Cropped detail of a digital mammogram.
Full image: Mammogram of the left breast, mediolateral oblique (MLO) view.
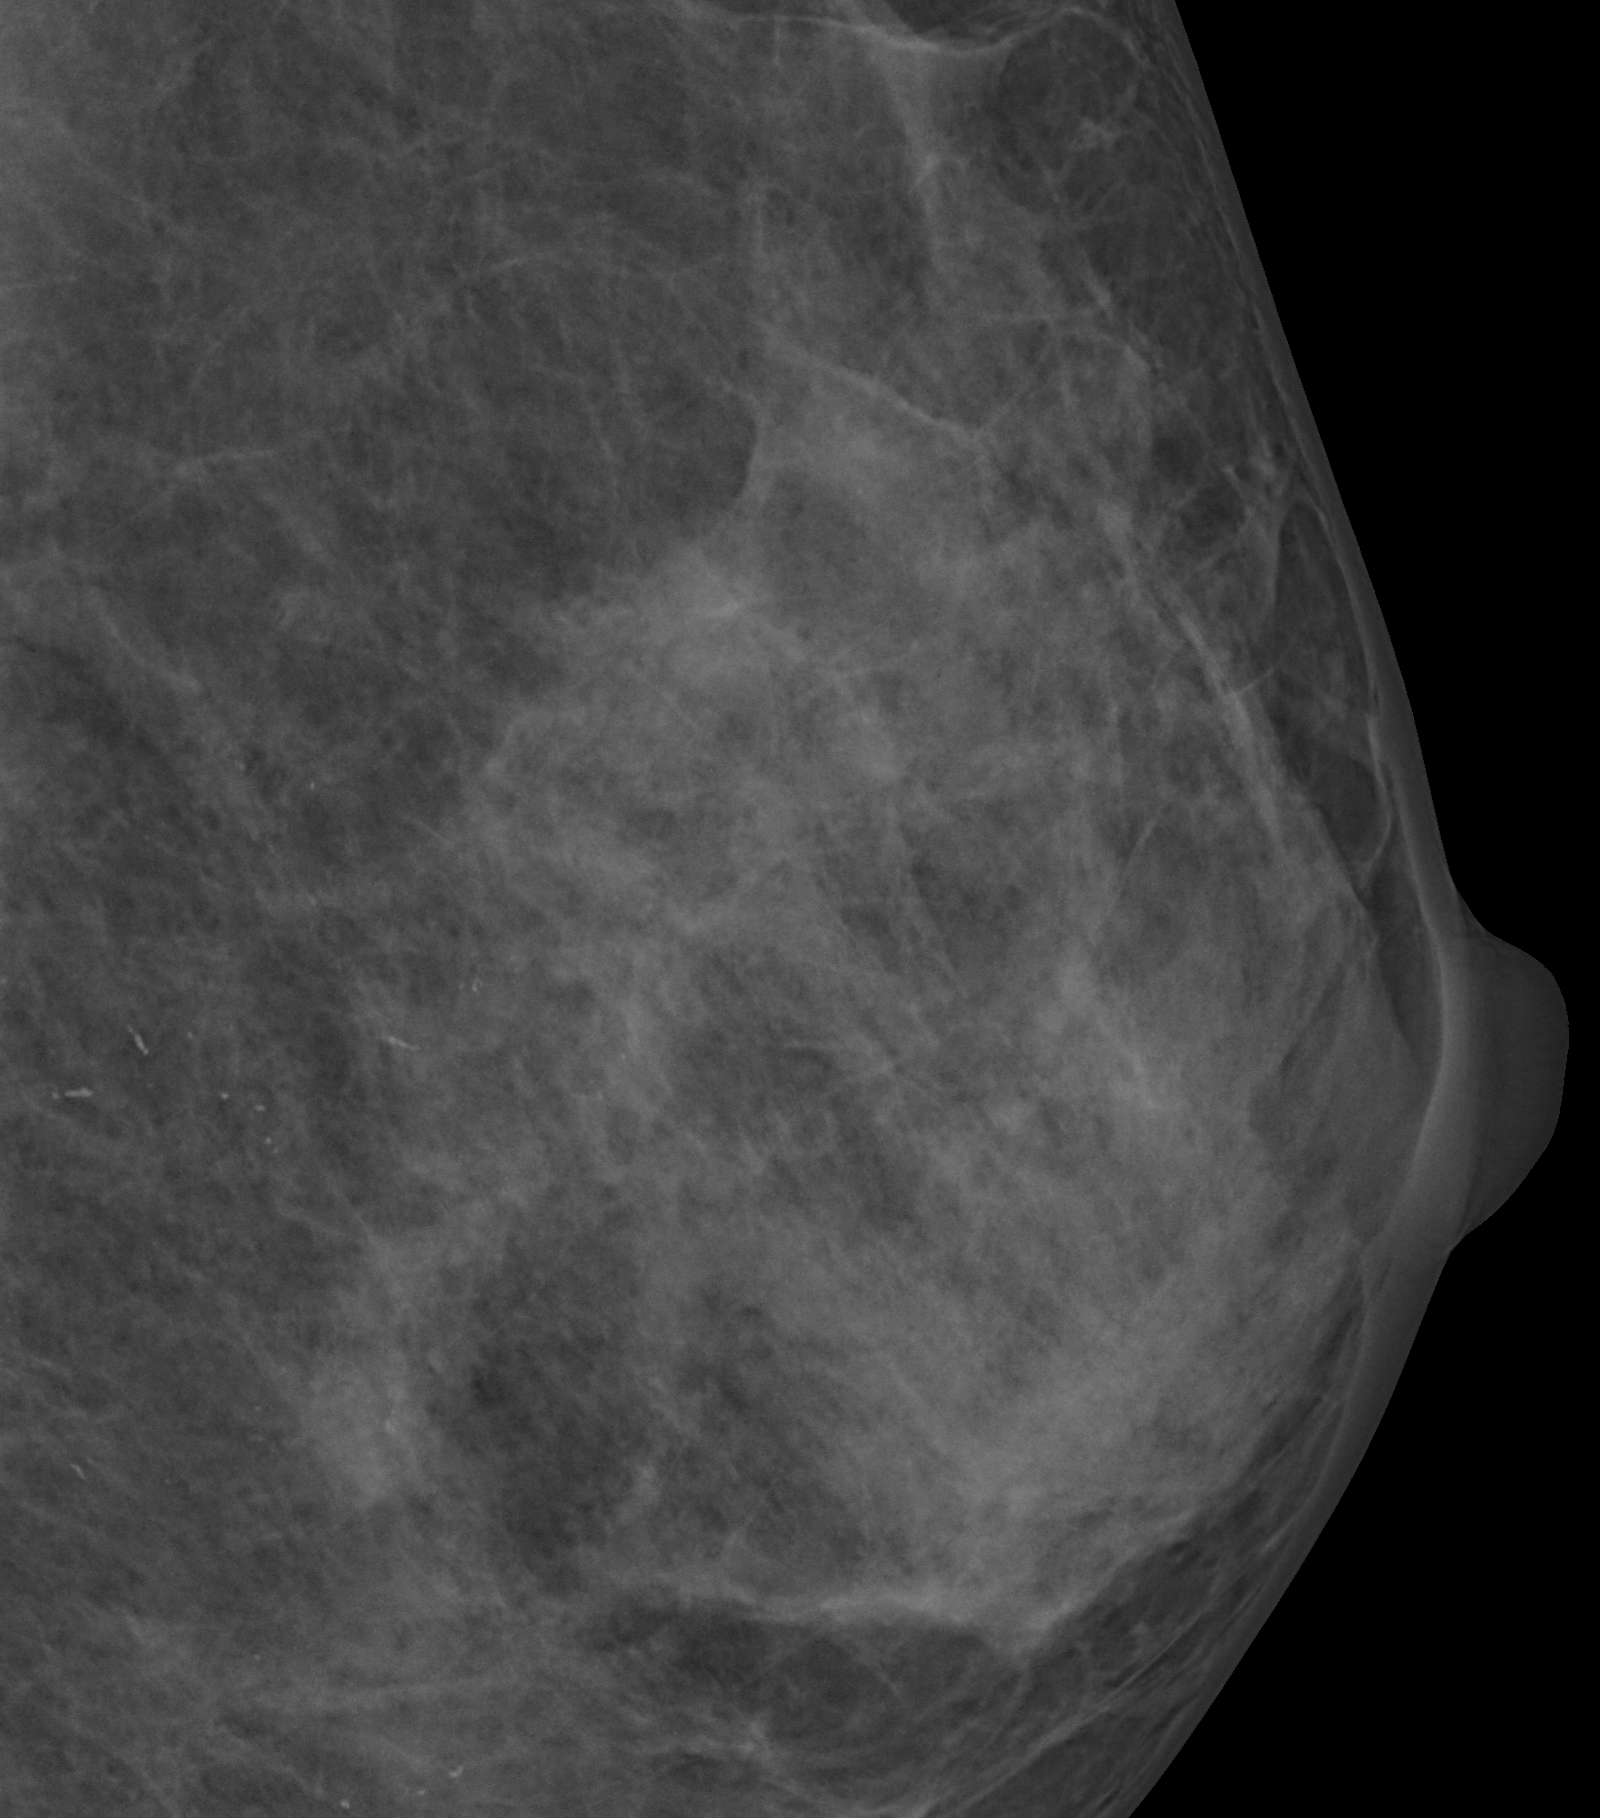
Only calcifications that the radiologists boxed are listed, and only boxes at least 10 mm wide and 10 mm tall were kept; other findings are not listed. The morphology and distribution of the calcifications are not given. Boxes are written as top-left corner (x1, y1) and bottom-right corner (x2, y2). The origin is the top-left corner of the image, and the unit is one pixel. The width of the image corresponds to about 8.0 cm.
The radiologists marked microcalcifications: {"x1": 19, "y1": 871, "x2": 595, "y2": 1233}.
Size of the box: about 29 x 18 mm (width x height).